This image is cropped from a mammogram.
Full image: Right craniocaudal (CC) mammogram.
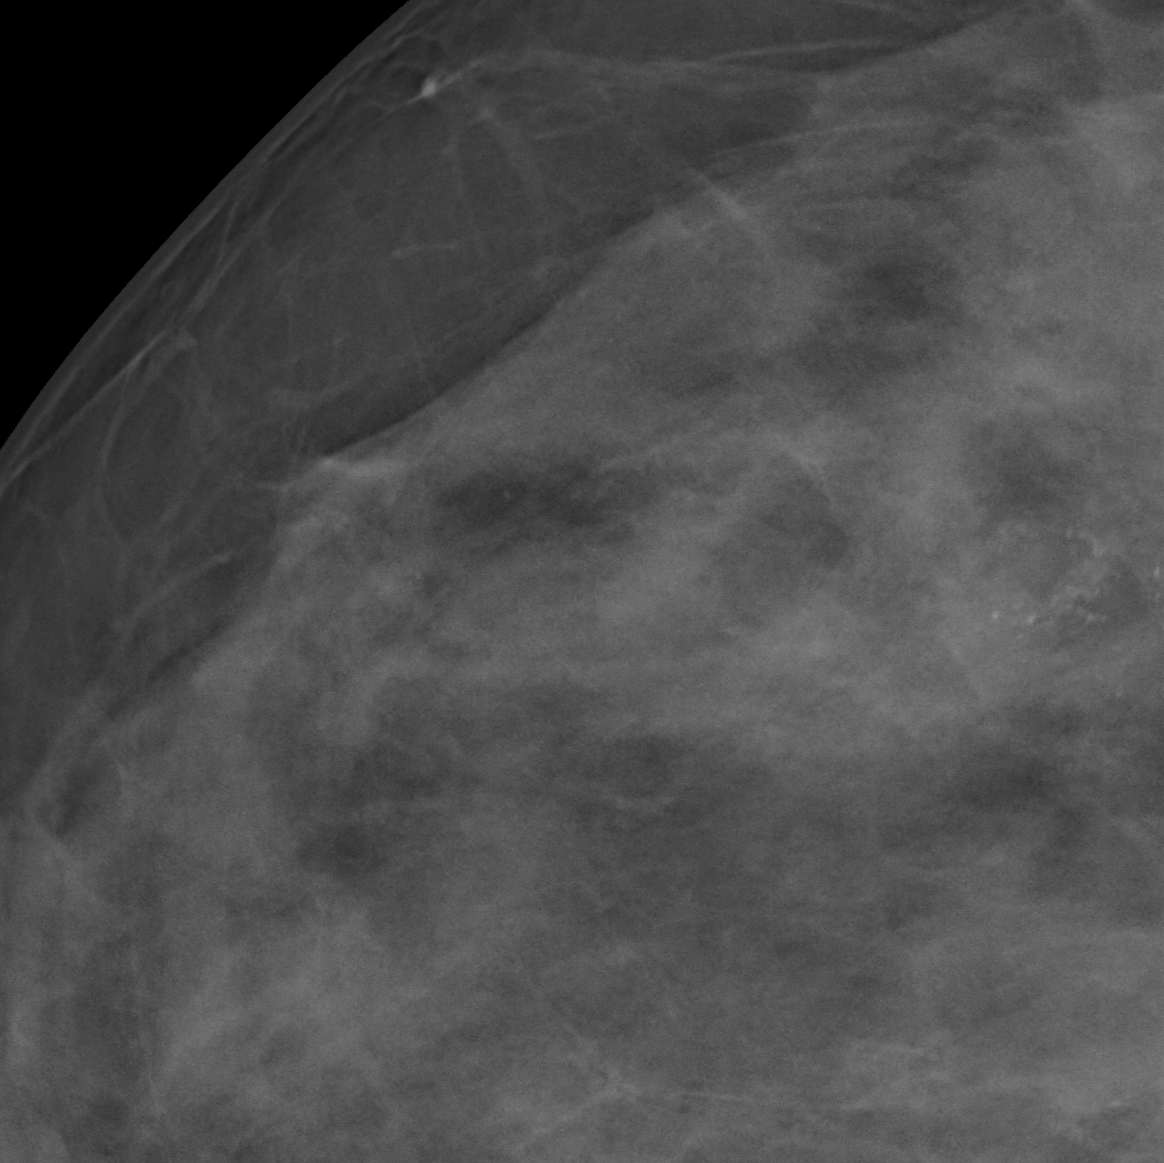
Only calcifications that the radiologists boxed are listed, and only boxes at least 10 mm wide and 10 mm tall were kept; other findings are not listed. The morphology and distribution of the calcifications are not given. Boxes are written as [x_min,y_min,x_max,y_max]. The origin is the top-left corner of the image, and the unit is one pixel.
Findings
The radiologists marked calcifications: [905,499,1162,760].